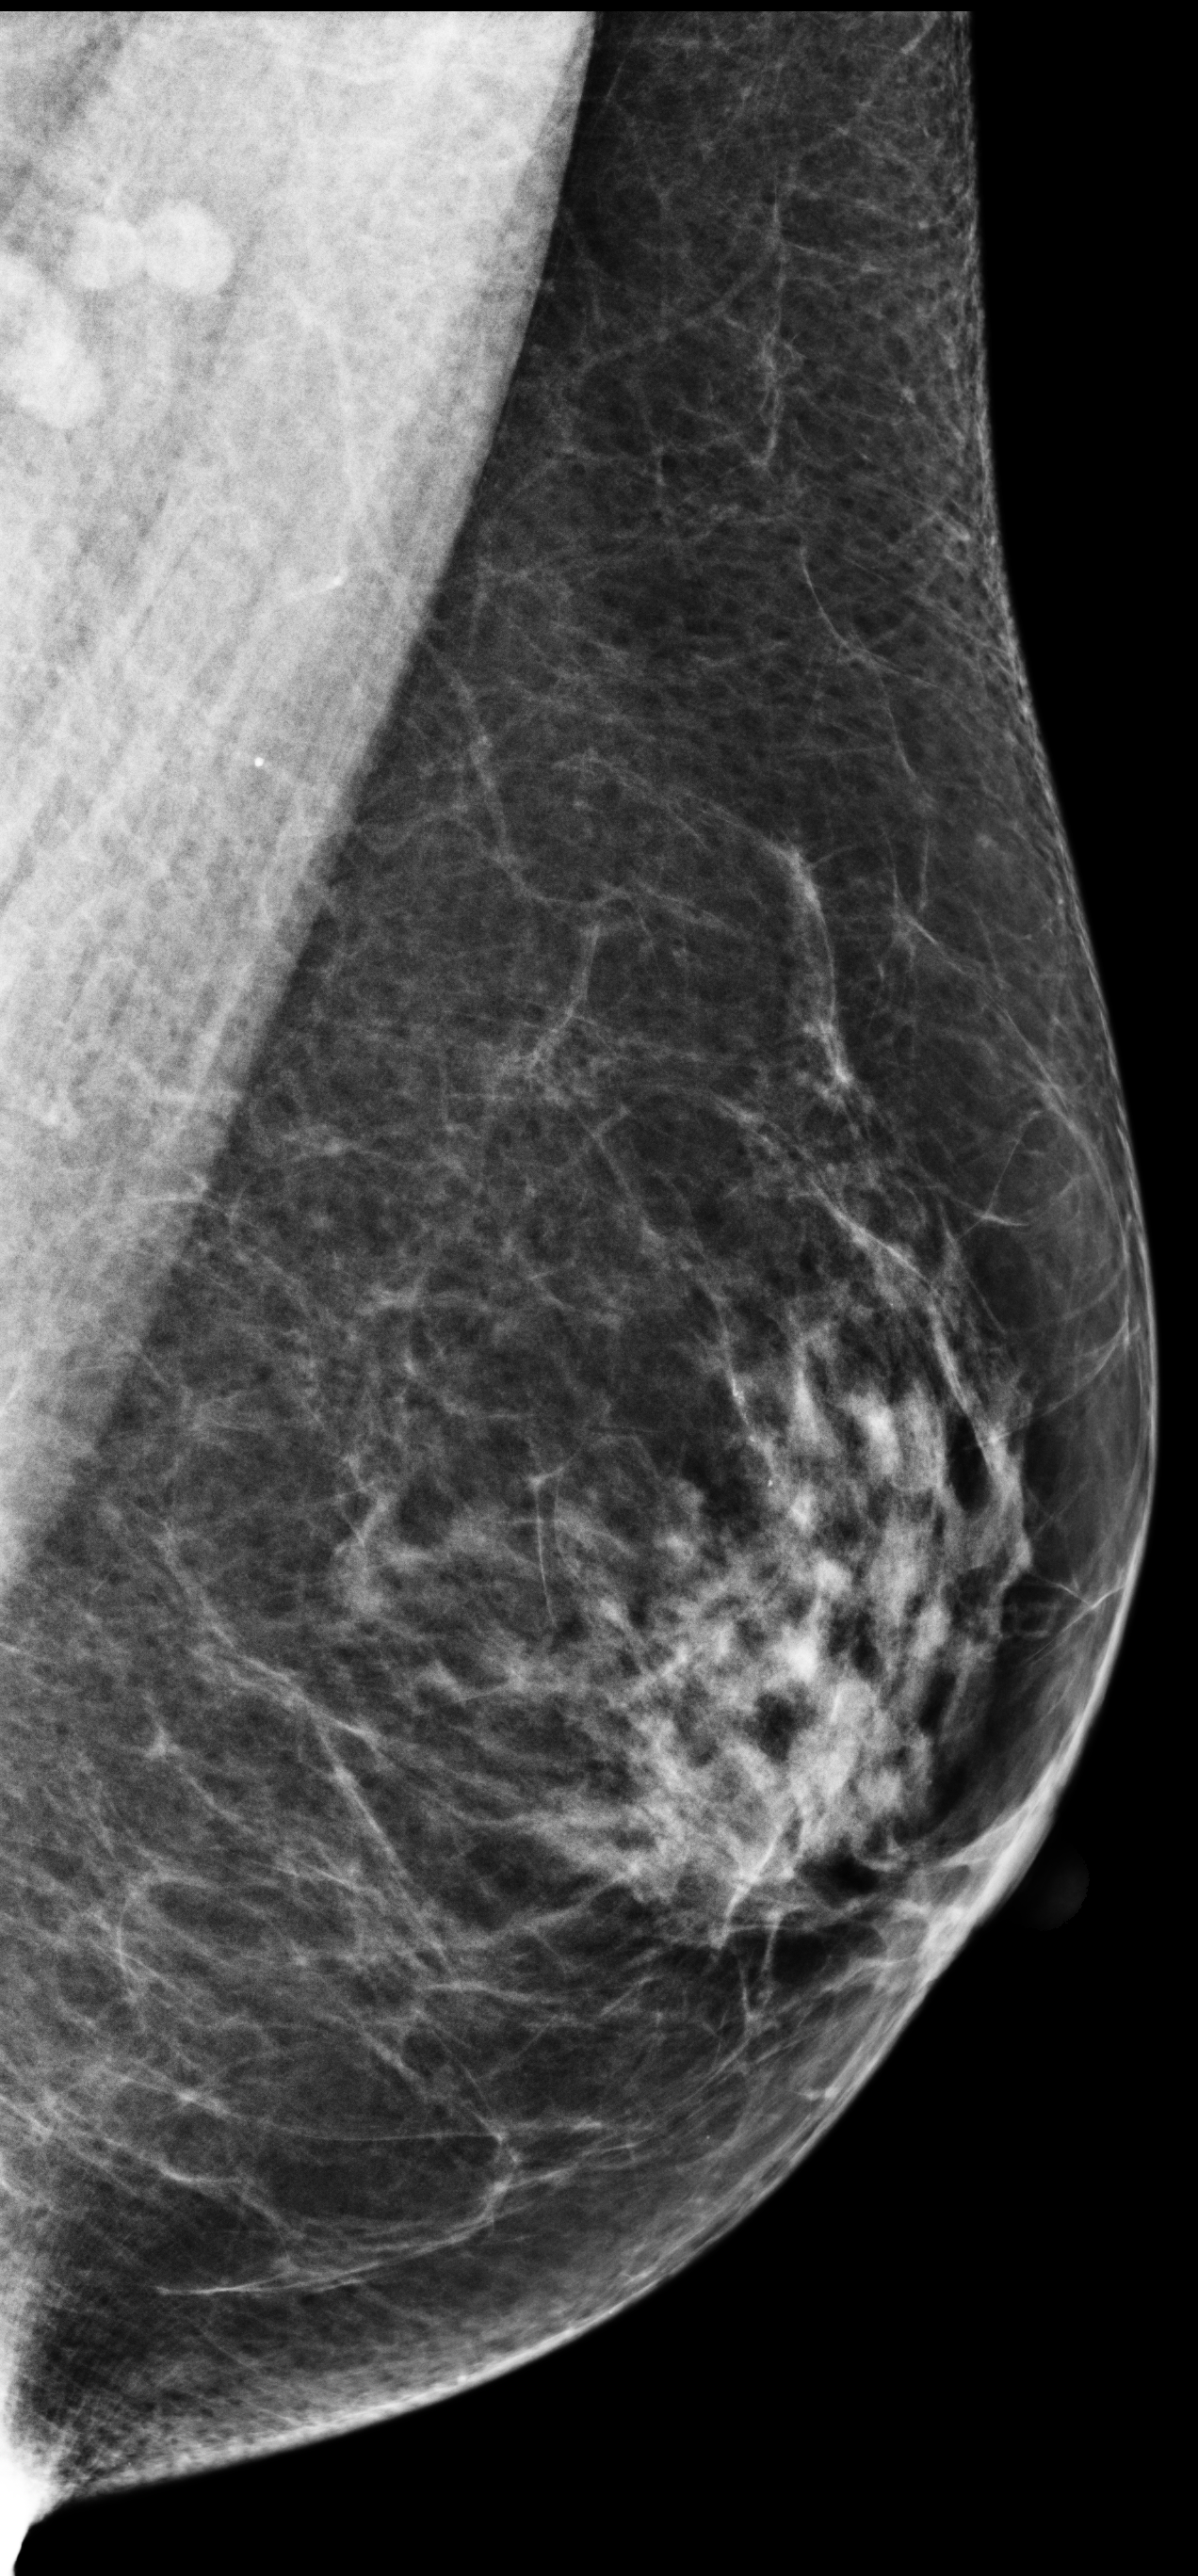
Mediolateral oblique (MLO) view, left breast, digital mammogram.
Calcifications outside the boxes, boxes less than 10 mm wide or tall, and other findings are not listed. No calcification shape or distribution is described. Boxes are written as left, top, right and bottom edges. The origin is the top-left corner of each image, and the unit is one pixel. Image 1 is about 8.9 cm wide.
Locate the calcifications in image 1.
Marked in image 1: microcalcifications, at {"left": 694, "top": 1321, "right": 840, "bottom": 1513}.
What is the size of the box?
Size of the box: about 11 x 14 mm (width x height).
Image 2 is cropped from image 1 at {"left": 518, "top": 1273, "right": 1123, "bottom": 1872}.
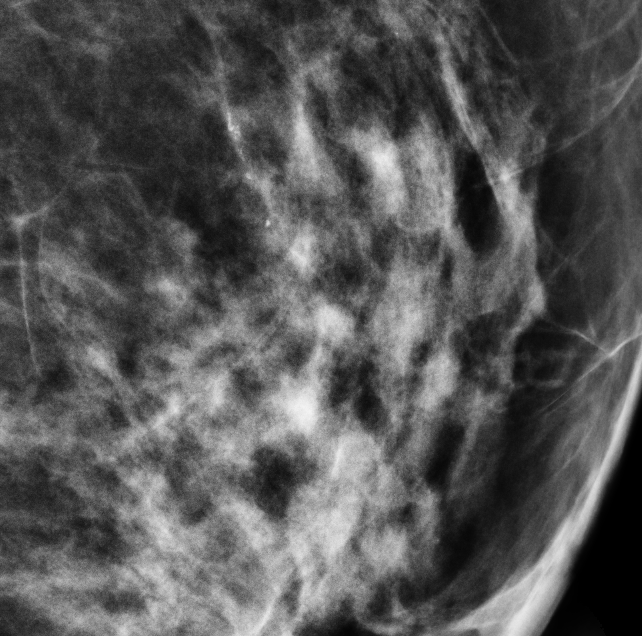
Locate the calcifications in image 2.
In image 2, one box marks microcalcifications, at {"left": 187, "top": 51, "right": 342, "bottom": 255}.